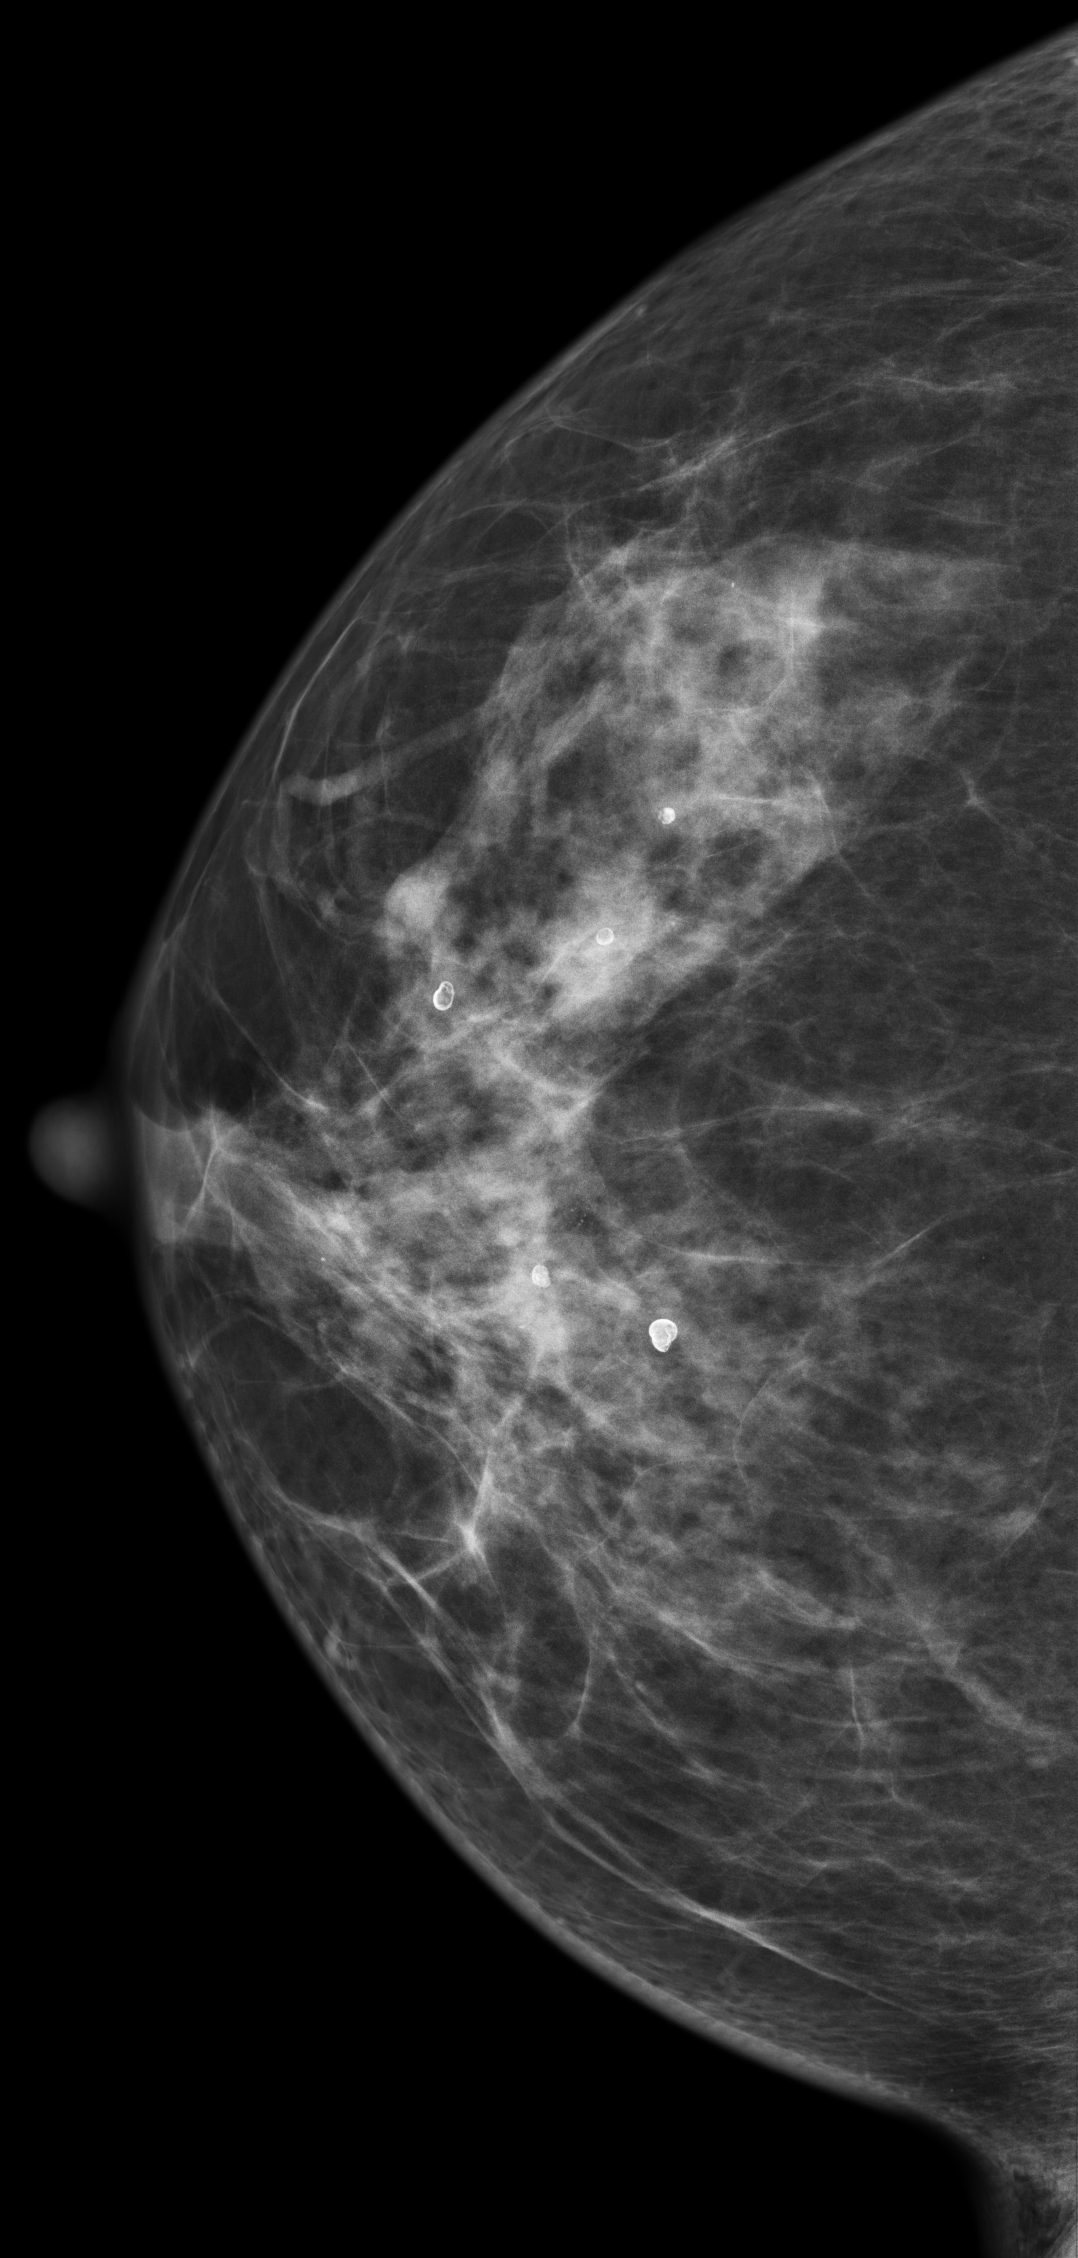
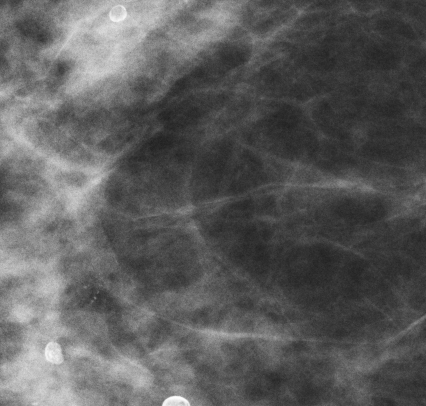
Right CC mammogram.
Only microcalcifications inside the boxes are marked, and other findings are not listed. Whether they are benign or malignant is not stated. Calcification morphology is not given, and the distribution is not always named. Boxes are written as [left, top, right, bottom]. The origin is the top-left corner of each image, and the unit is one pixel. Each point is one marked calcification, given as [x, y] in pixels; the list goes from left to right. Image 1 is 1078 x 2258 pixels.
In image 1, one box marks microcalcifications, at [542, 1187, 615, 1244].
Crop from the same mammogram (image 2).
Within this crop (image 2) the box around the marked calcifications lies at [55, 264, 128, 321].
Individual microcalcifications marked in image 2 (4): [85, 287], [92, 301], [95, 298], [97, 291].